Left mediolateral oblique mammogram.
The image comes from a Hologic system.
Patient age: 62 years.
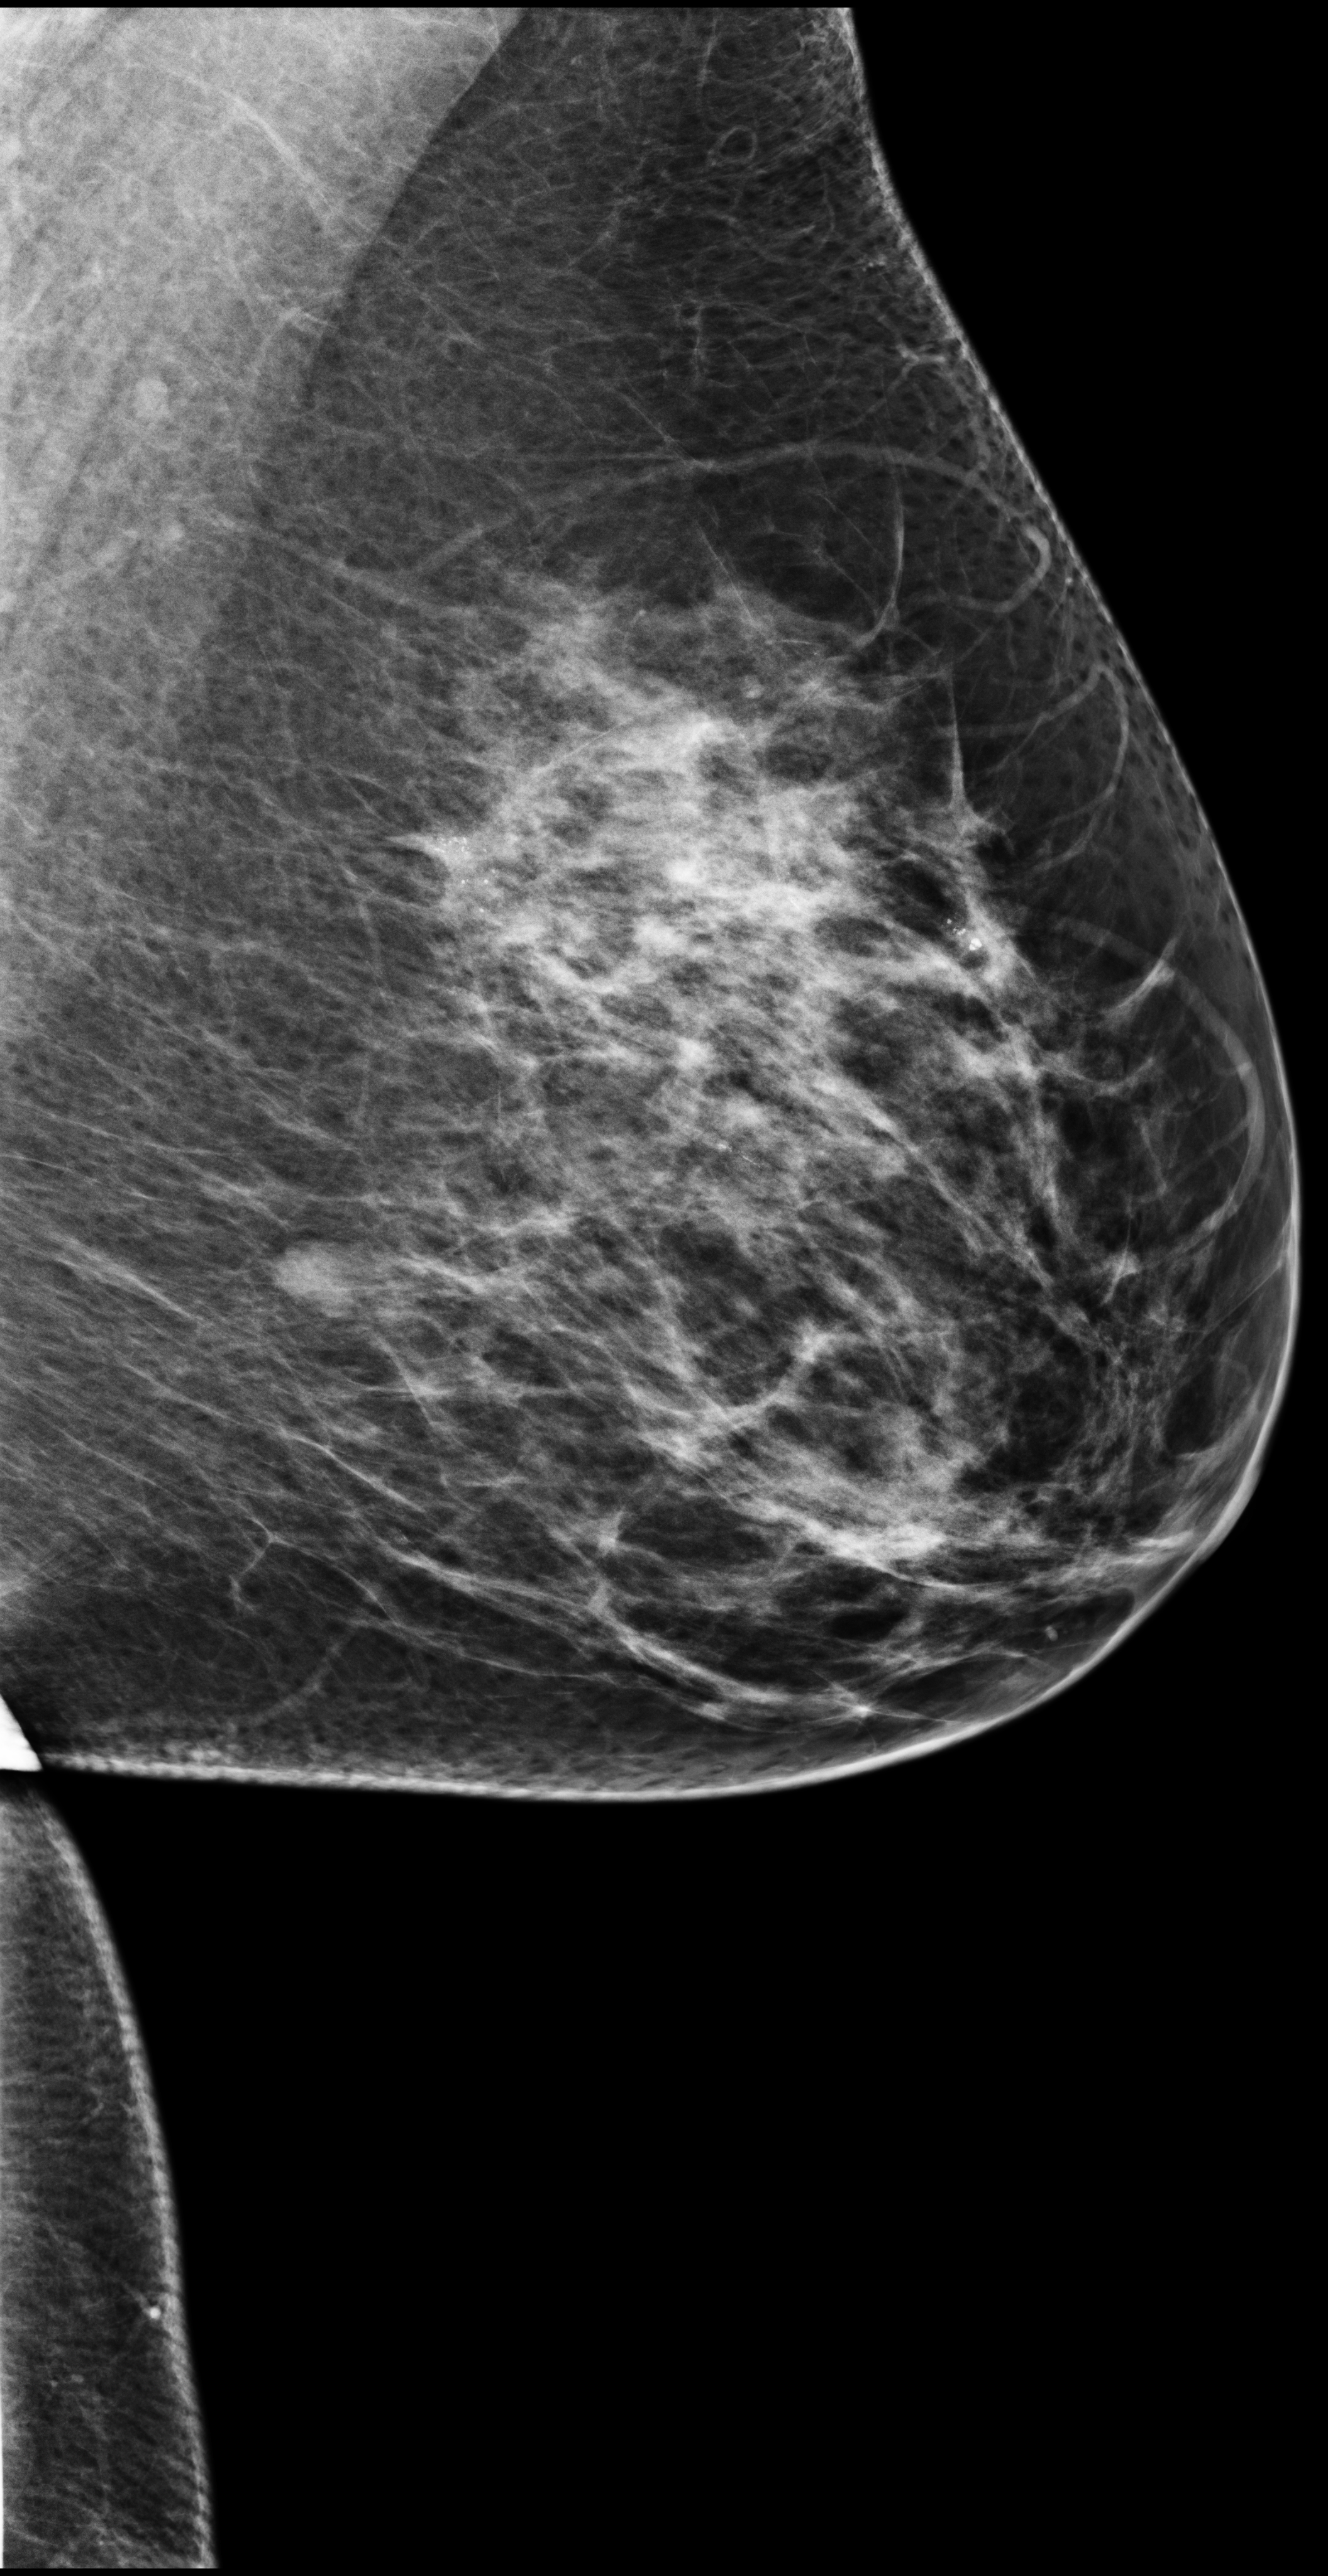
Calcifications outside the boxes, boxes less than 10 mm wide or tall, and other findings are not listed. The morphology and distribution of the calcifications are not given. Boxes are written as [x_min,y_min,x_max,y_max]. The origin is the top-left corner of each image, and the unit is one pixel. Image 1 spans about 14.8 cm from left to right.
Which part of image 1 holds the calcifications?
In image 1, one box marks microcalcifications, at [421,803,550,941].
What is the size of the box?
The box measures about 14 x 15 mm (width x height).
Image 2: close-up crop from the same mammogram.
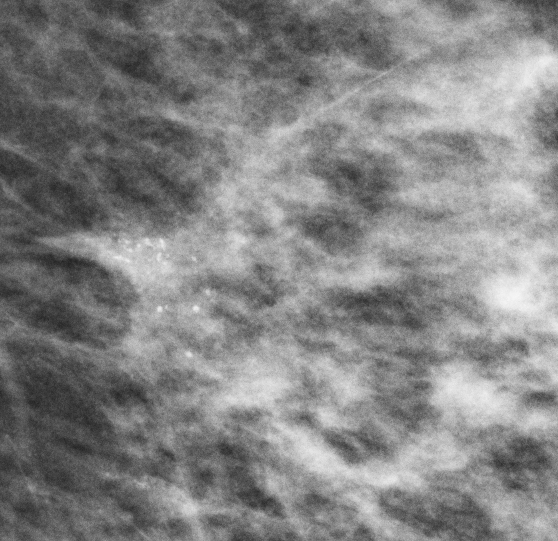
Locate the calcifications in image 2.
In image 2, the box around the marked calcifications lies at [92,184,297,404].